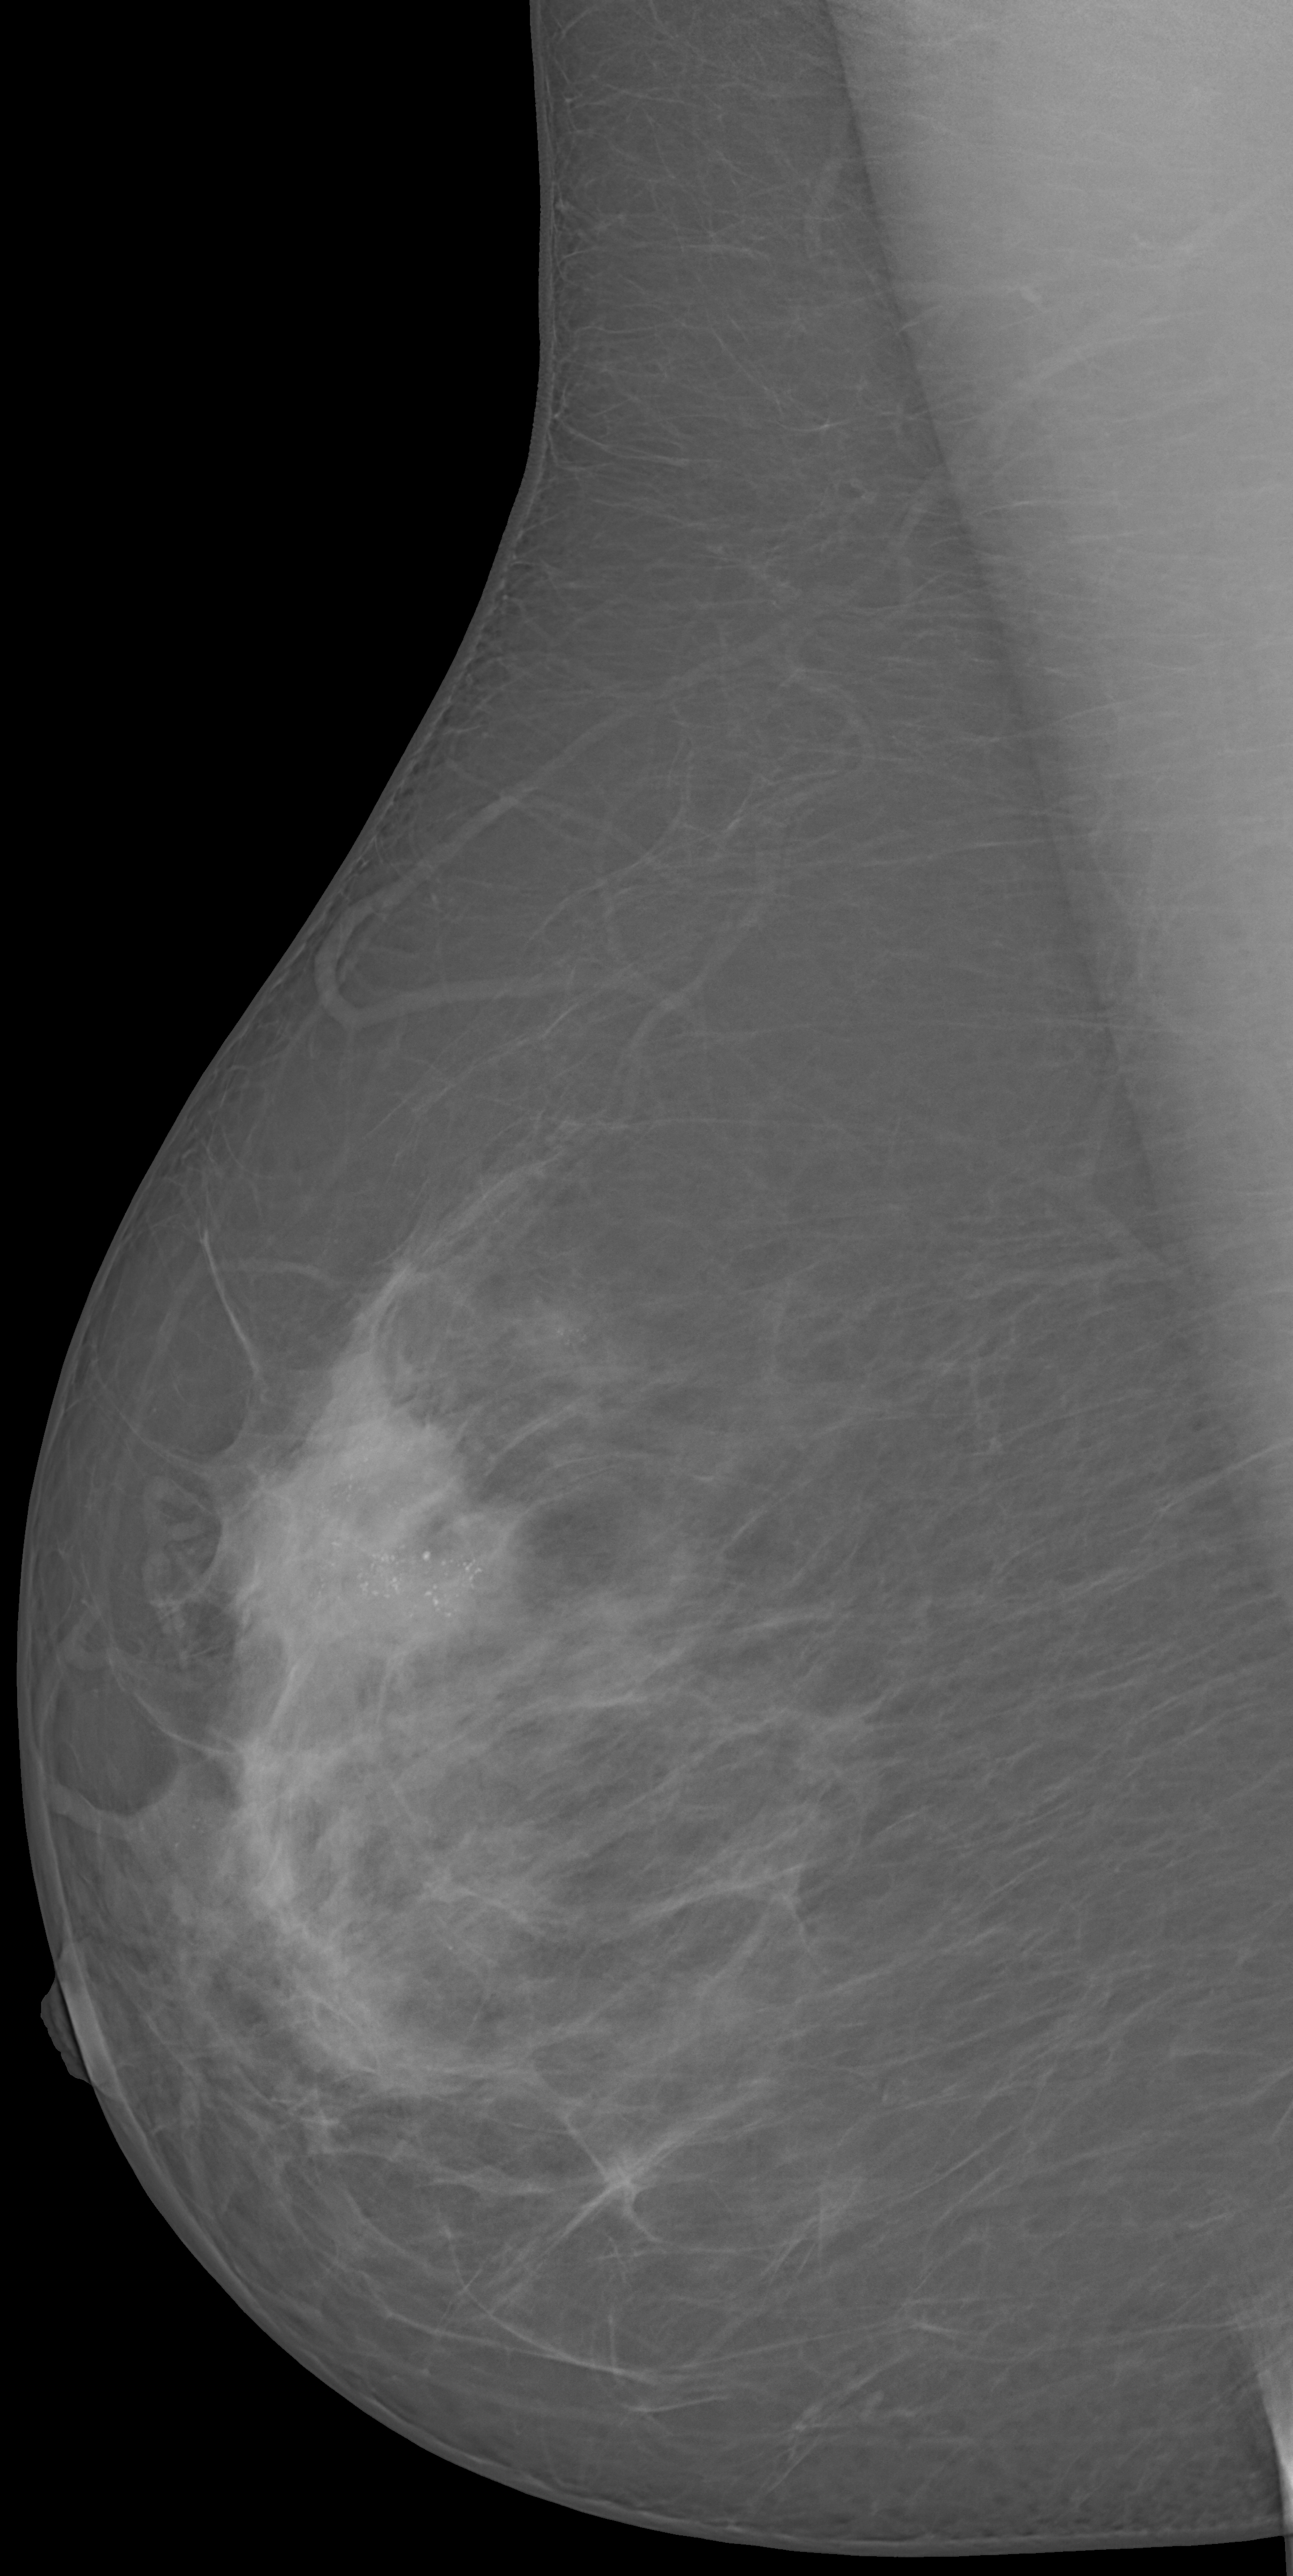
Digital mammography, right breast, mediolateral oblique projection.
The image comes from a Philips system.
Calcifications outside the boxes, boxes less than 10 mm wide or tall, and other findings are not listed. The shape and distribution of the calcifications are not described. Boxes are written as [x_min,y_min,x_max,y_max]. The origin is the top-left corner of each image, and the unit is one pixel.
In image 1, one box marks calcifications, at [224,1343,506,1658].
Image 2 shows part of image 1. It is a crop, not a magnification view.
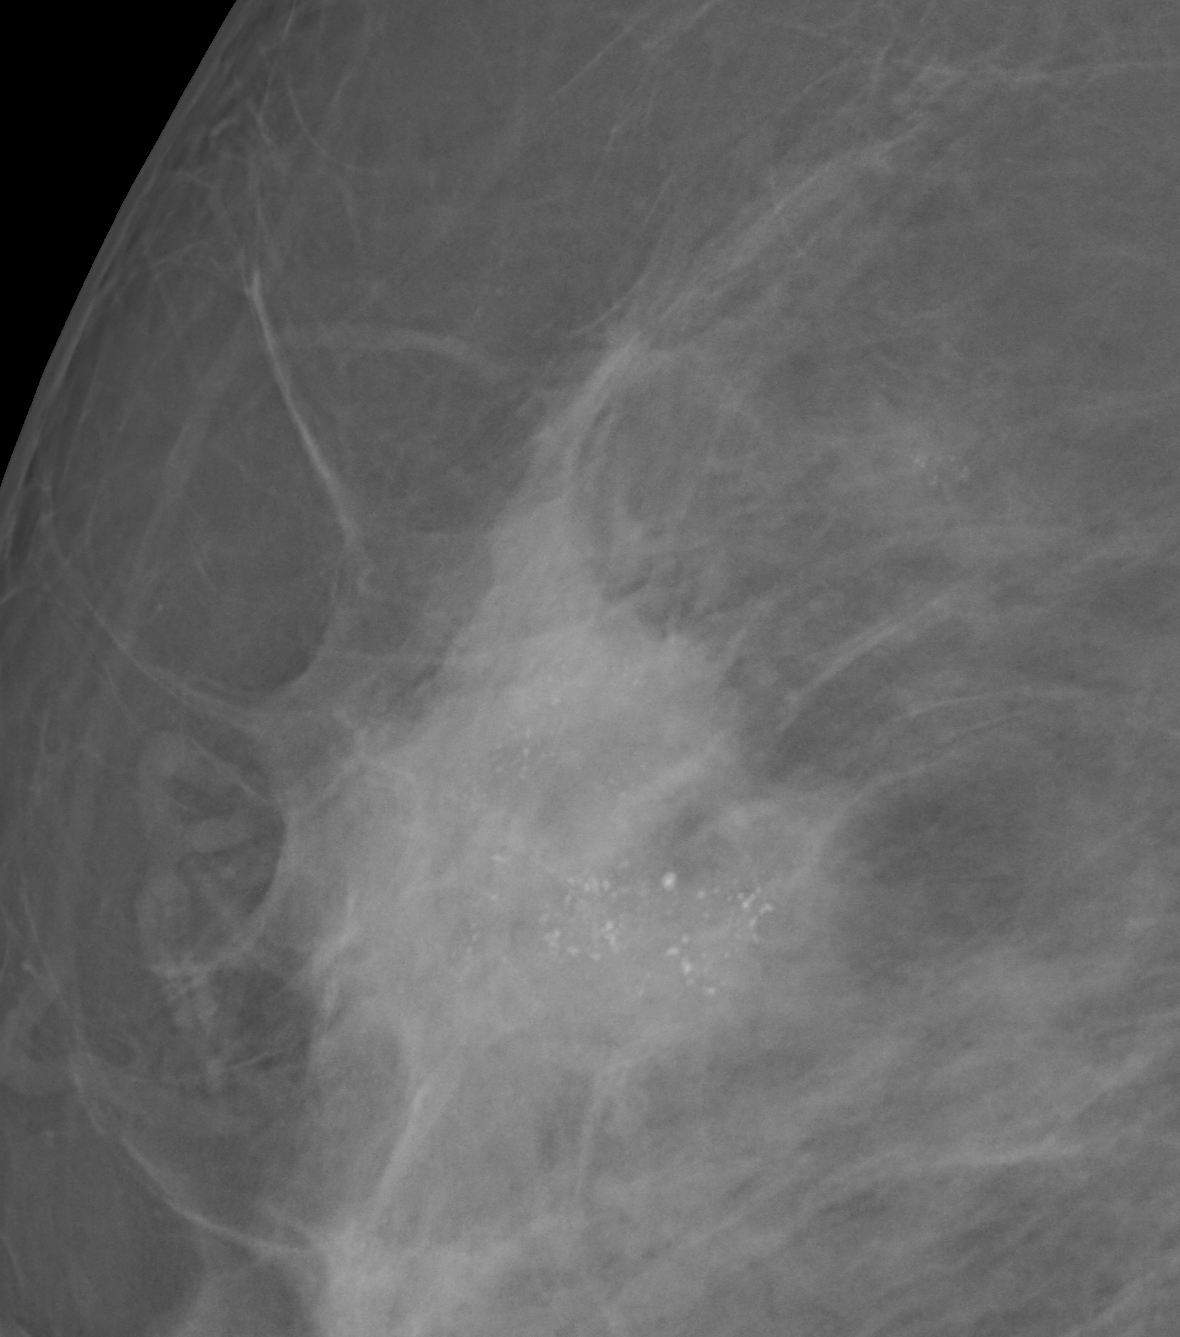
Within this crop (image 2) the box around the marked calcifications lies at [289,483,819,1073].